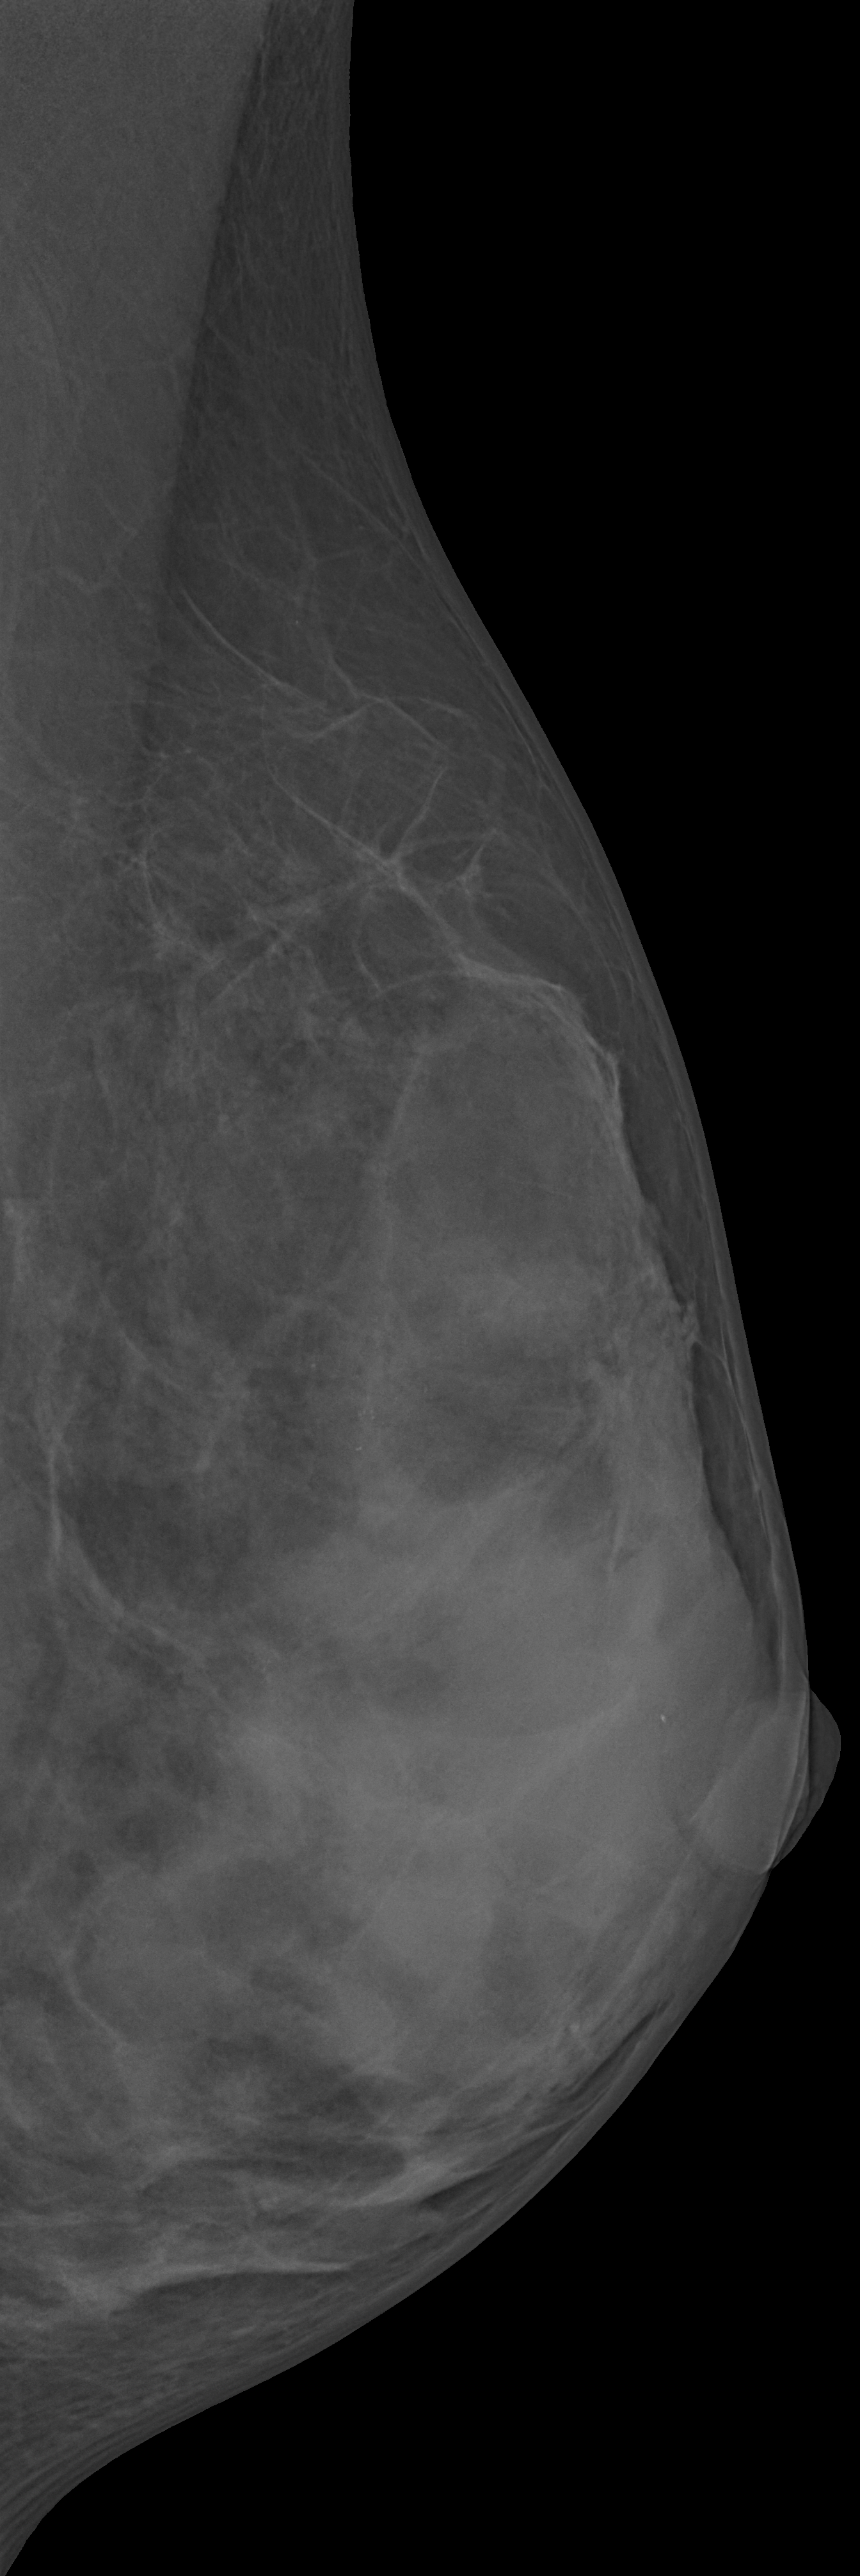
Mediolateral oblique view, left breast, digital mammogram.
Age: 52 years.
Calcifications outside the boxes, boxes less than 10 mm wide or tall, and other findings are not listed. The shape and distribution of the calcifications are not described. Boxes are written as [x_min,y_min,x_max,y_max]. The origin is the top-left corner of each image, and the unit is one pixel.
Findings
The radiologists marked microcalcifications in image 1: [299,1324,441,1506].
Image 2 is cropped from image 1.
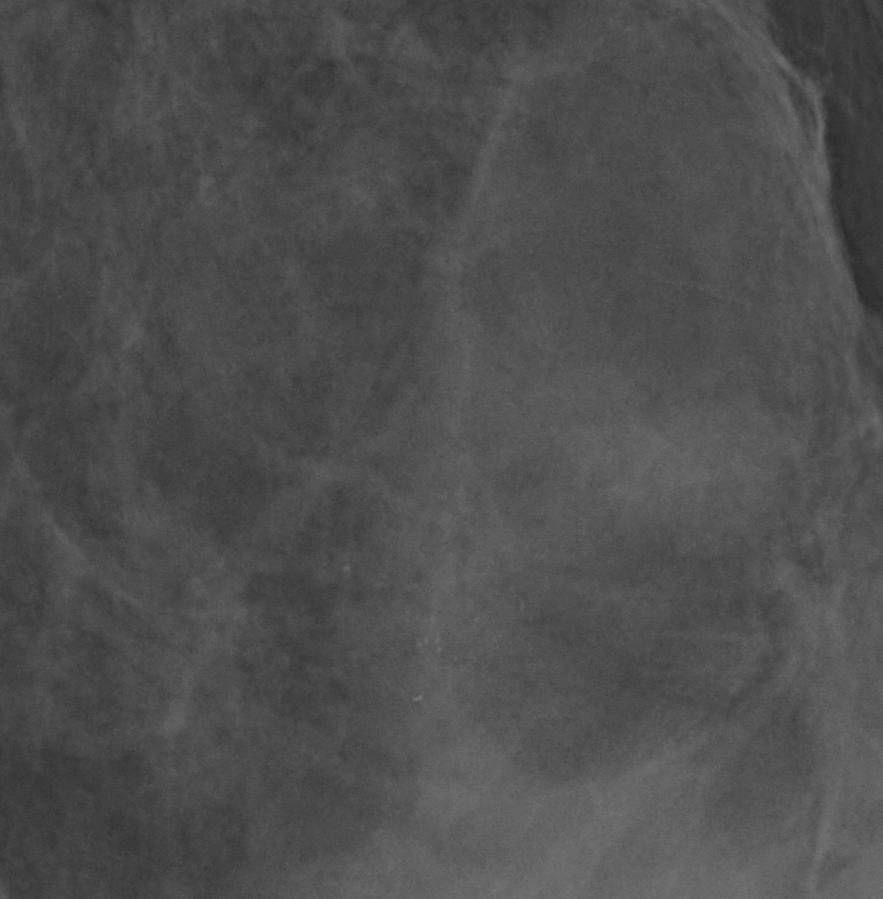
Within this crop (image 2) the box around the marked calcifications lies at [325,504,546,788].